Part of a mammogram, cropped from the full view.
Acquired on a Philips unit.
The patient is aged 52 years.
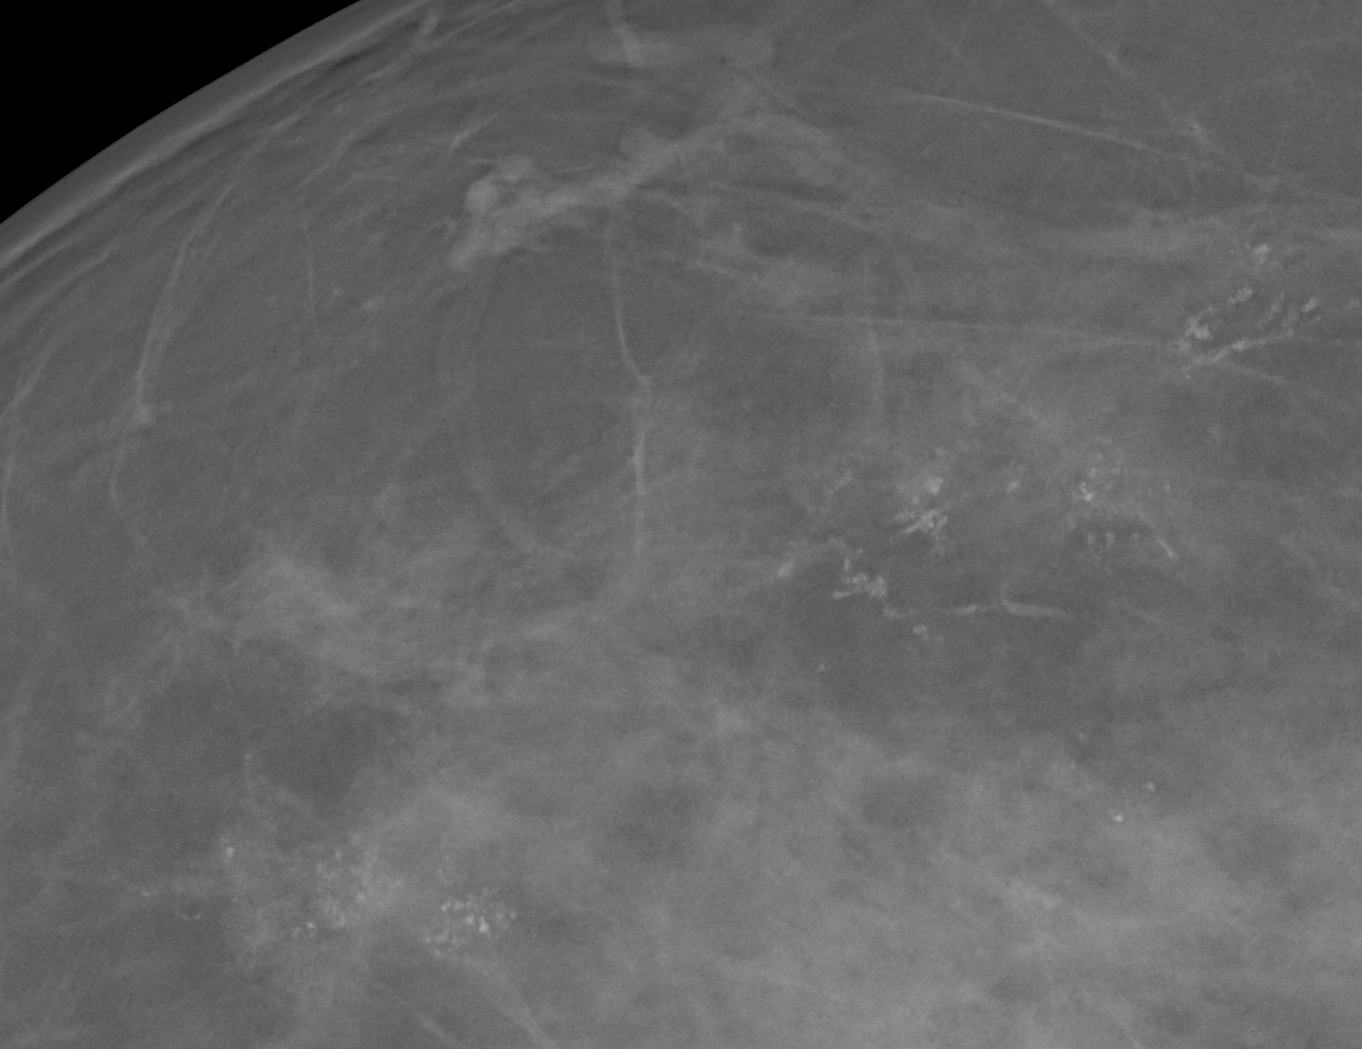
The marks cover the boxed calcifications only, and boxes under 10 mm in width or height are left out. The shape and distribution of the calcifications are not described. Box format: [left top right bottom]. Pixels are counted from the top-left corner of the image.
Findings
The radiologists marked microcalcifications: [153 820 528 1029] and [795 372 1057 670].